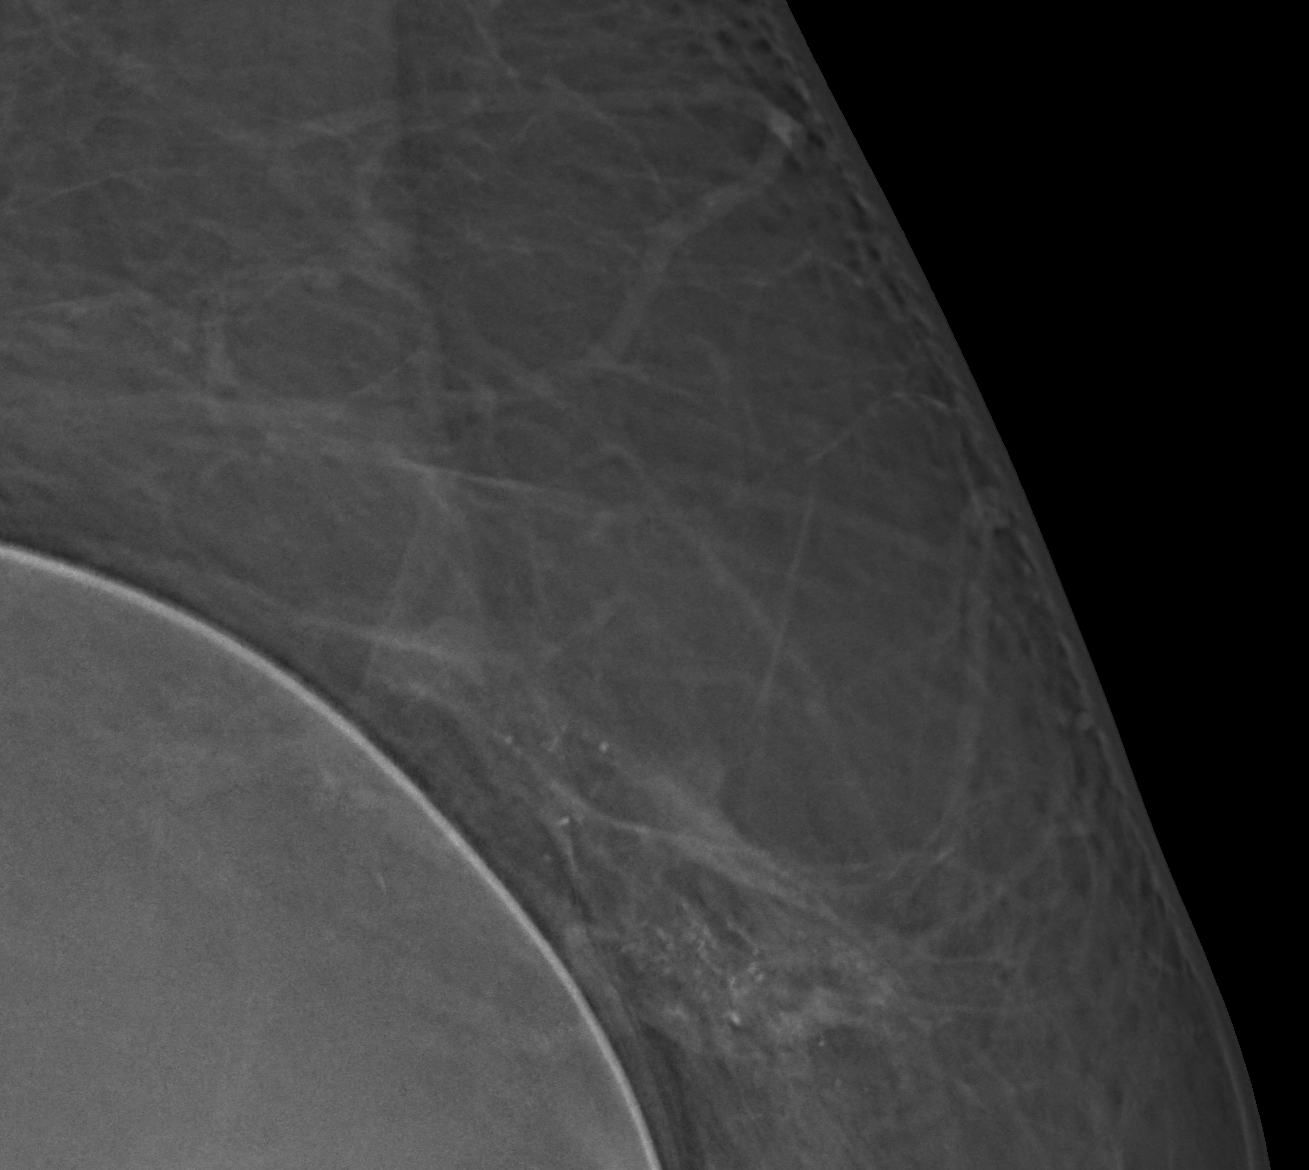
Close-up crop from a mammogram.
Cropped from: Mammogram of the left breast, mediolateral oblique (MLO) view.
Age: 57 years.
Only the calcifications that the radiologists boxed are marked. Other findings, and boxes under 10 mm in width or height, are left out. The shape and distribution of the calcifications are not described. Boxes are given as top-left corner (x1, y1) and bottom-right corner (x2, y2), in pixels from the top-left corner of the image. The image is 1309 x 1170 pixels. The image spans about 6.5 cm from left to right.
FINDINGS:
In the image, one box marks microcalcifications, at (x1=456, y1=705, x2=854, y2=1113).
Size of the box: about 20 x 20 mm (width x height).